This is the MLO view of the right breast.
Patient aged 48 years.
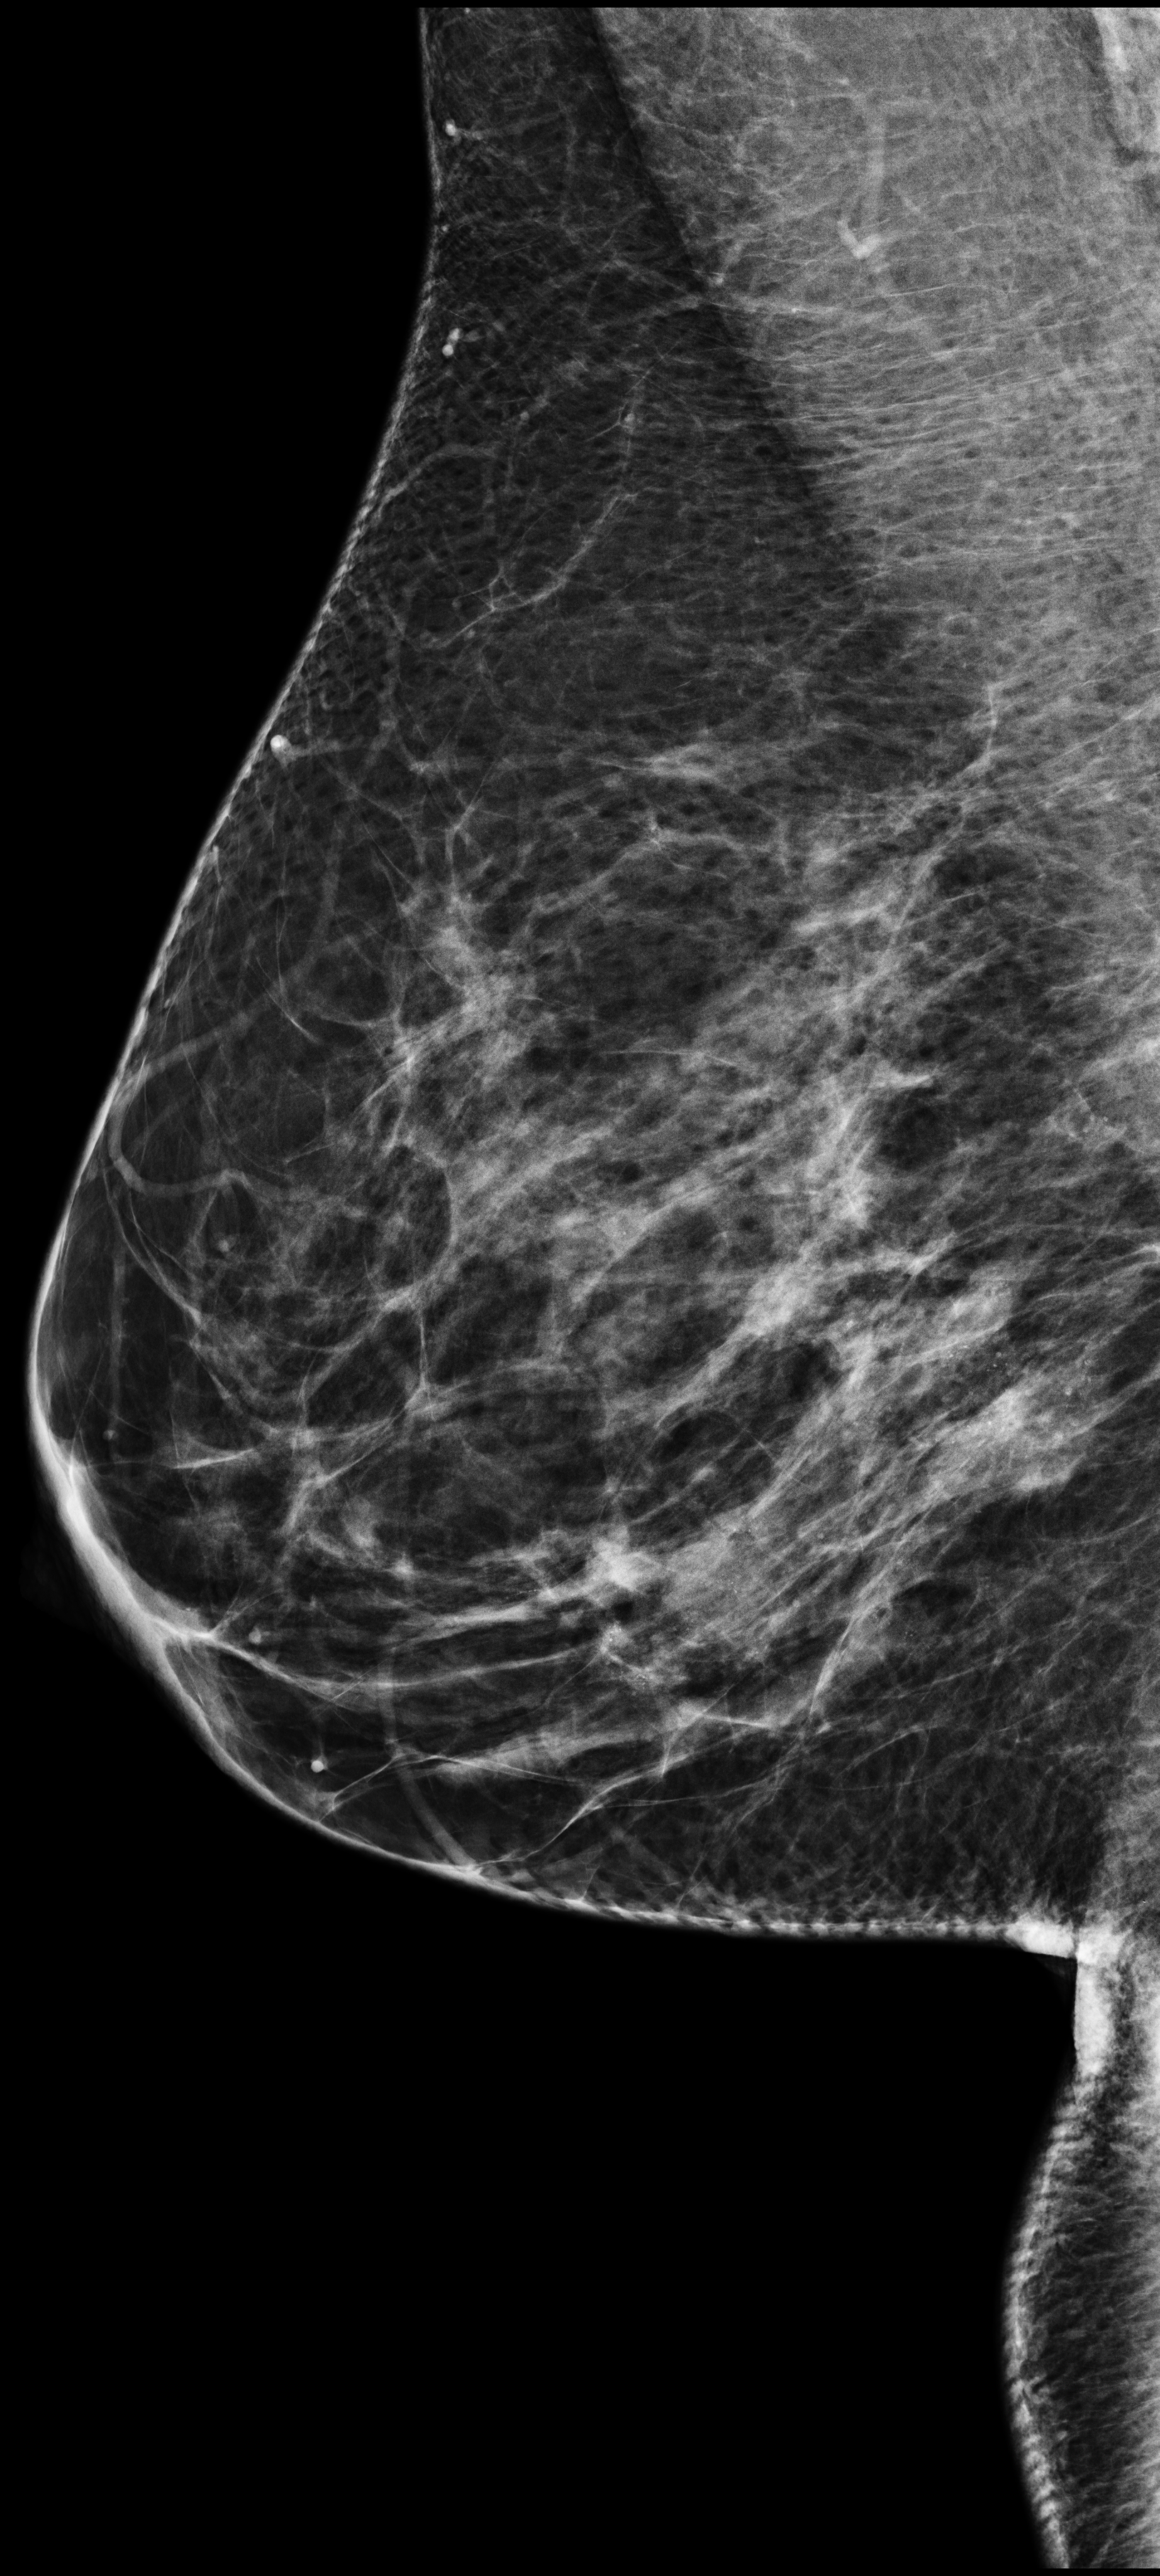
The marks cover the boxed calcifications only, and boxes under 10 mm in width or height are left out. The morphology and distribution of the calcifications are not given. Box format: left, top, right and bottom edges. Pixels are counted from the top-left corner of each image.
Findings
The radiologists marked calcifications in image 1: {"left": 895, "top": 1307, "right": 1135, "bottom": 1431}.
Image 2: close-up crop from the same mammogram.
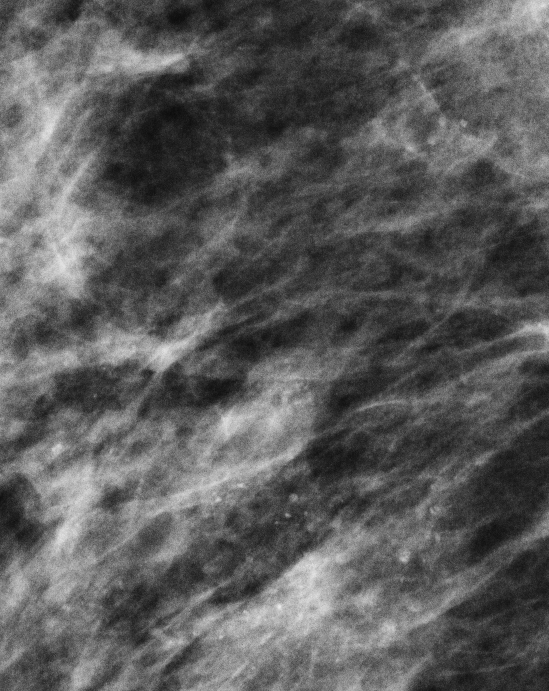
Marked in image 2: calcifications, at {"left": 128, "top": 423, "right": 511, "bottom": 619}.